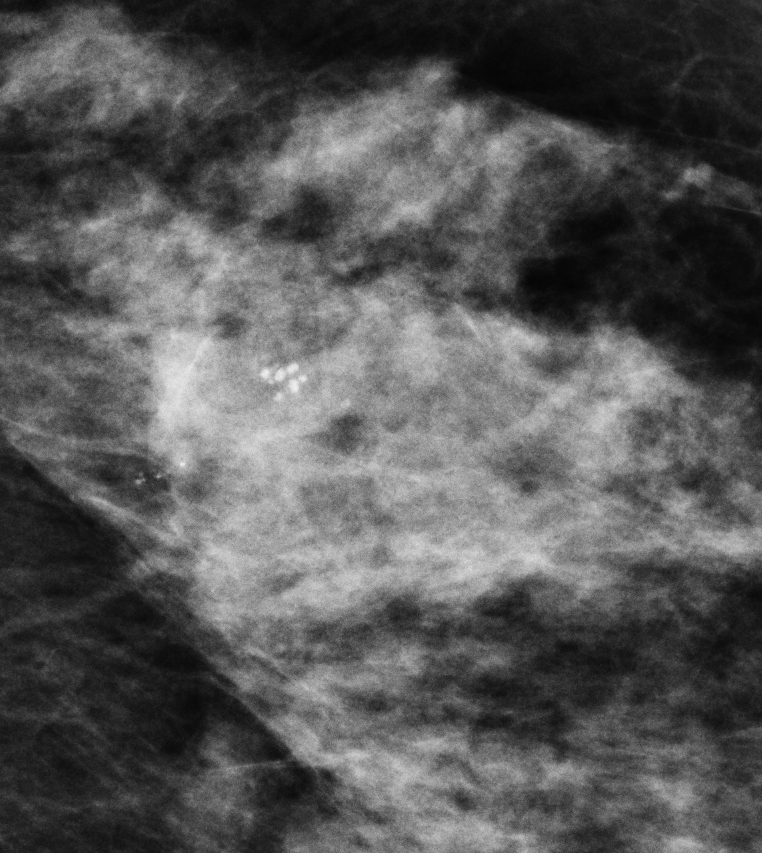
Part of a mammogram, cropped from the full view.
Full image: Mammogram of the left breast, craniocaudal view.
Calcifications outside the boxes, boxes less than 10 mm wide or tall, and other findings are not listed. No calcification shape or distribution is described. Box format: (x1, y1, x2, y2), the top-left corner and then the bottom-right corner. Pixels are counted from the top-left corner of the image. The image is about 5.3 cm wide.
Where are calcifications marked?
Marked: calcifications, at (132, 341, 334, 488).
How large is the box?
Size of the box: about 14 x 10 mm (width x height).